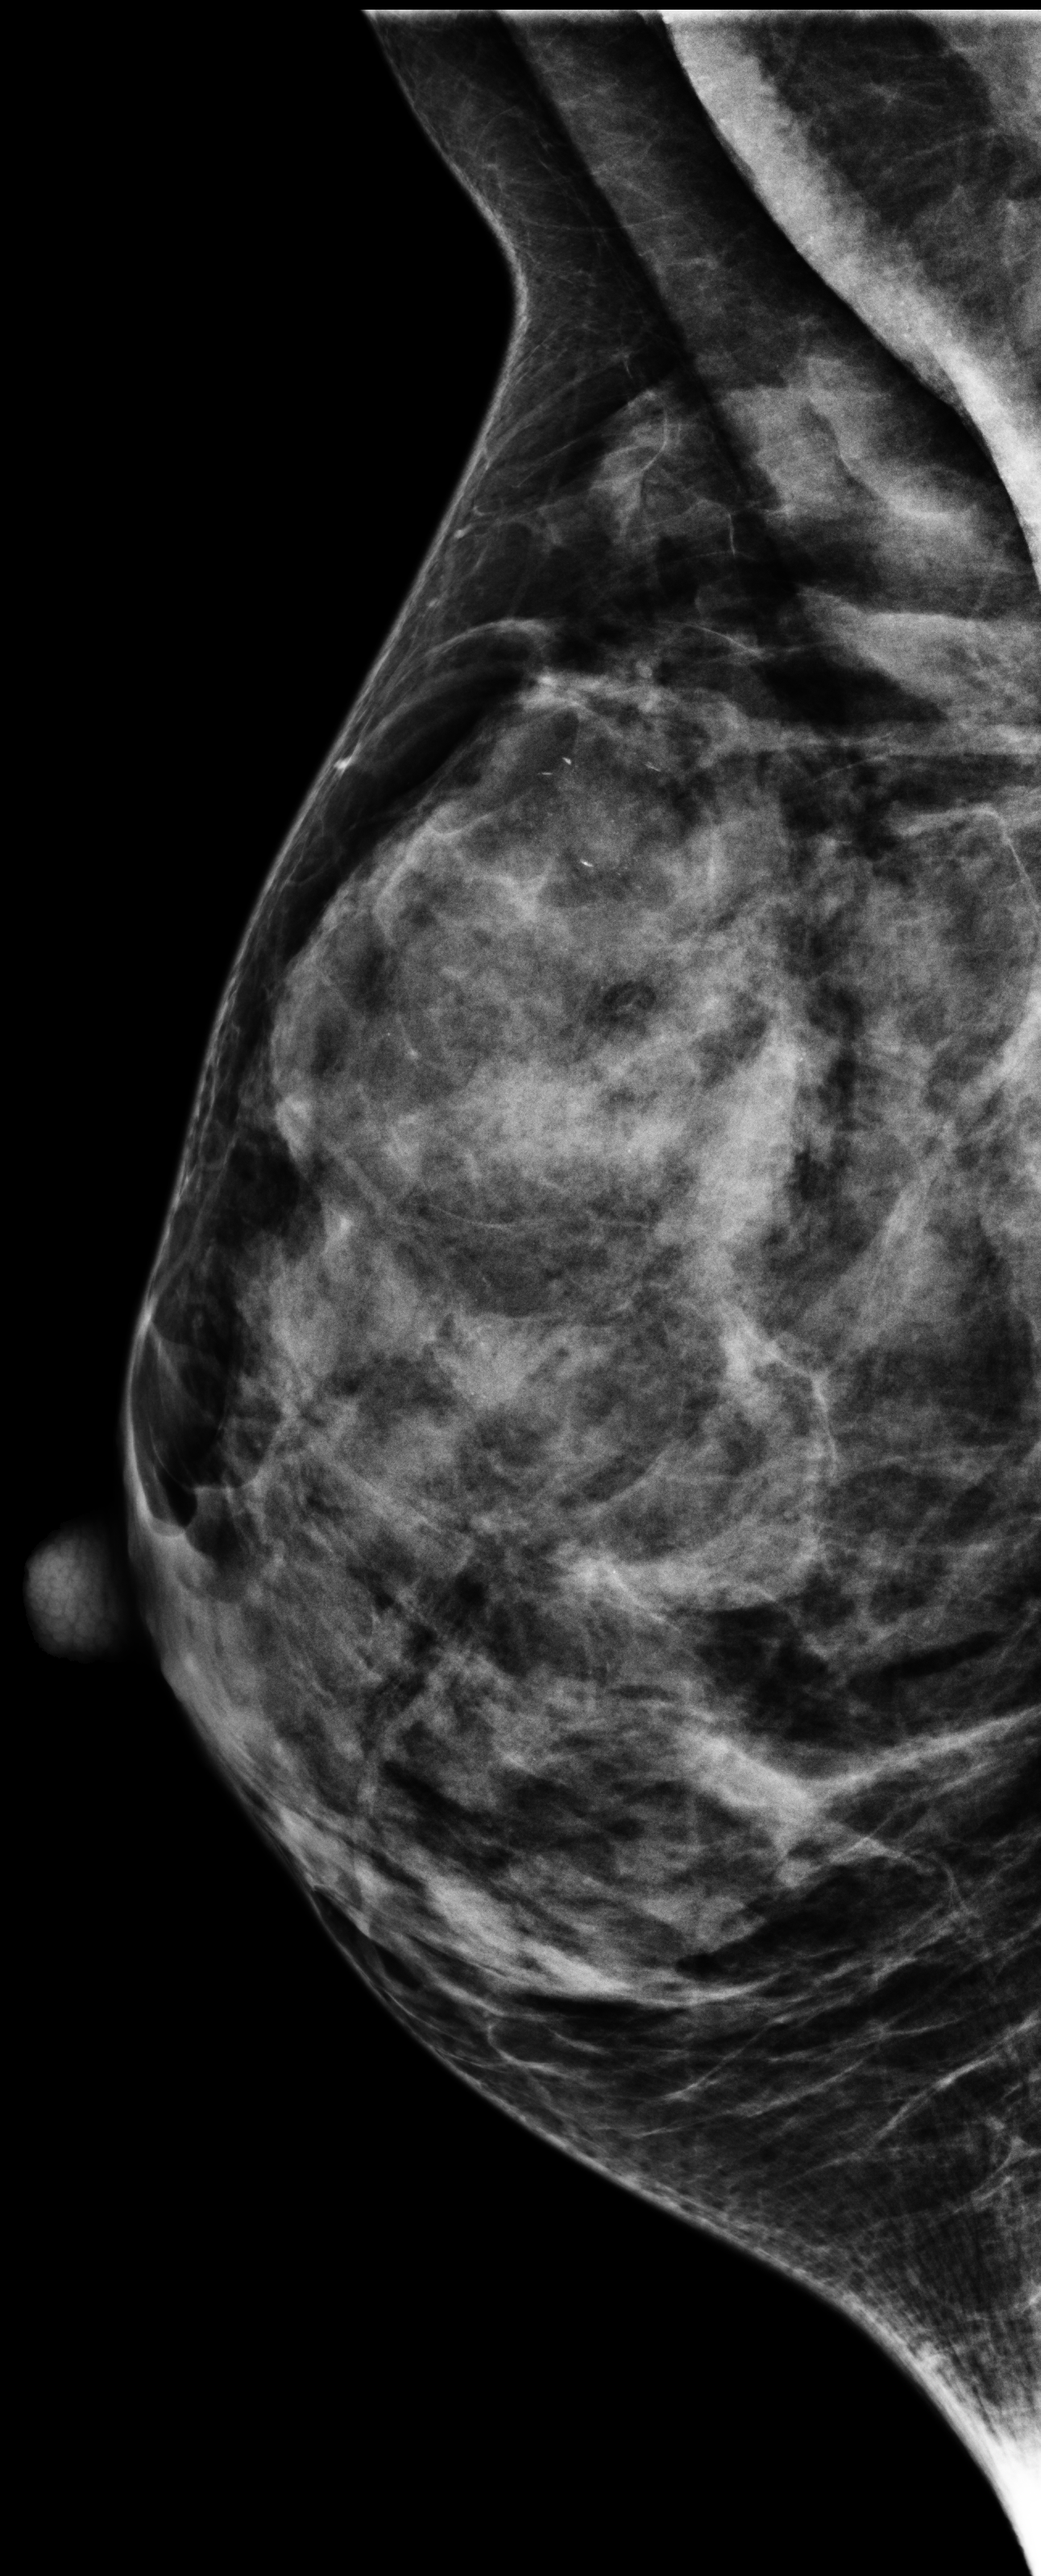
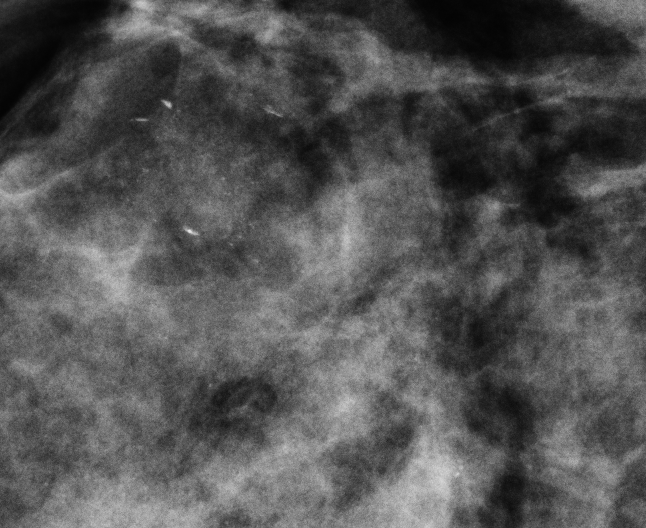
Digital mammography, right breast, MLO projection.
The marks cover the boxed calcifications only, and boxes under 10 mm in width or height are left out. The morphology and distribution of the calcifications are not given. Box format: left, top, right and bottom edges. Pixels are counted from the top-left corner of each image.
Calcifications are marked in image 1 (one box): {"left": 513, "top": 719, "right": 694, "bottom": 896}.
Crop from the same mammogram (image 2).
Within this crop (image 2) the box around the marked calcifications lies at {"left": 100, "top": 52, "right": 324, "bottom": 272}.